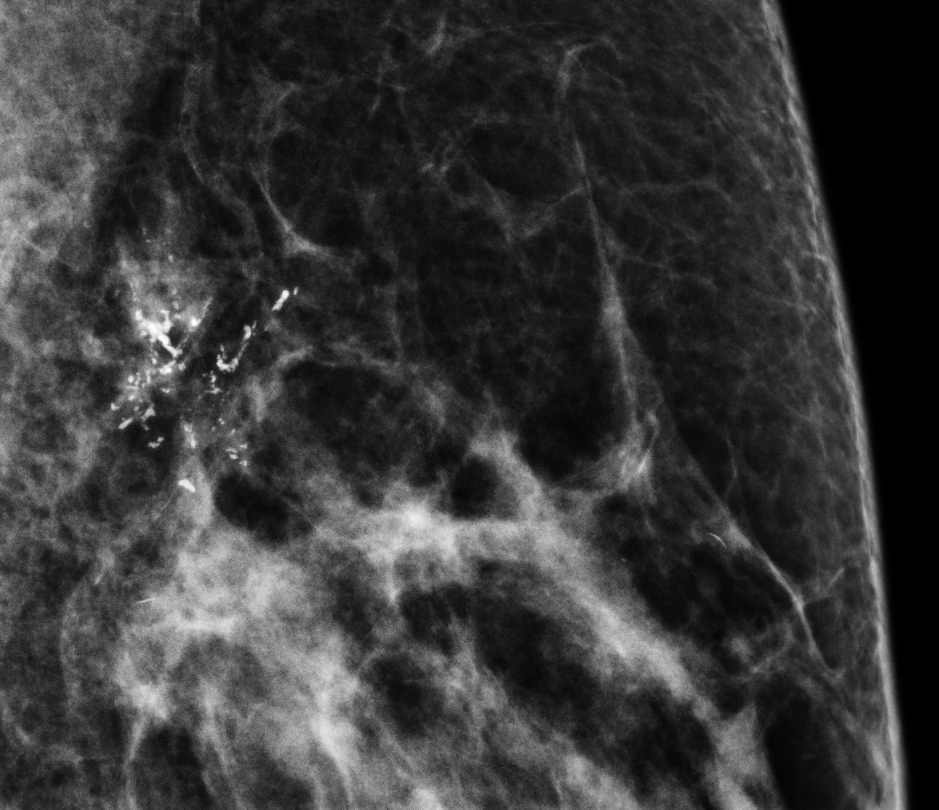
Cropped detail of a digital mammogram.
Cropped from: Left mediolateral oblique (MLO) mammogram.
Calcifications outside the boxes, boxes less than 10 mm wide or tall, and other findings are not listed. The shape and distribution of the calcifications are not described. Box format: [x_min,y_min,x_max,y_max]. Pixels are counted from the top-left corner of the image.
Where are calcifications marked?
Microcalcifications are marked (one box): [76,219,307,509].